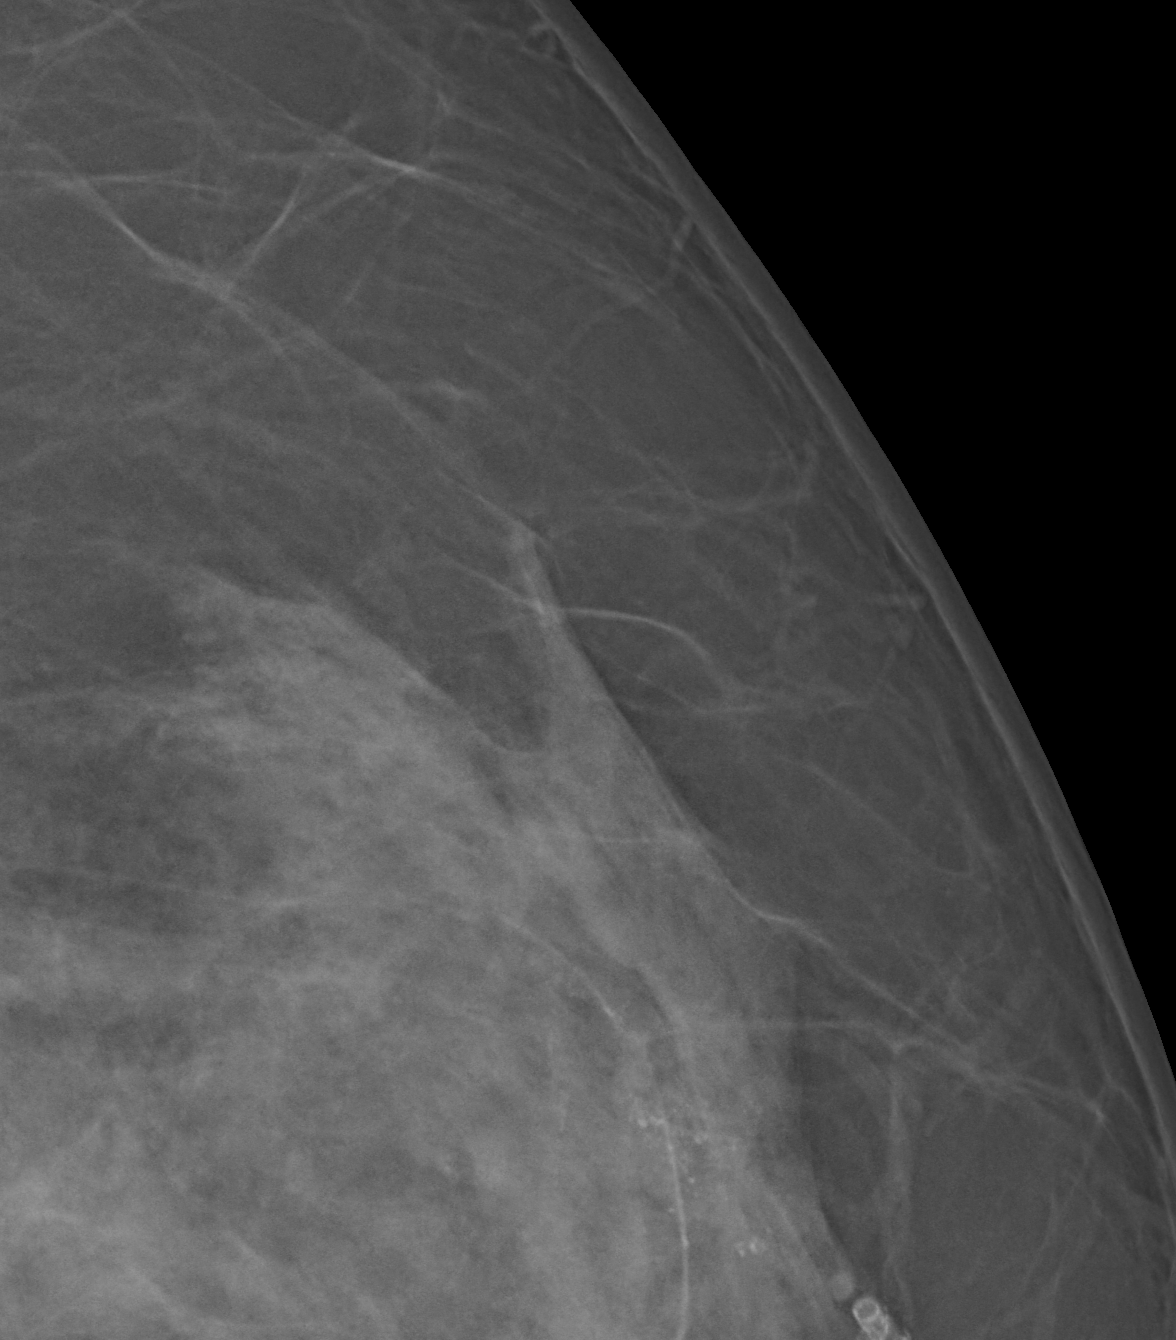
Close-up crop from a mammogram.
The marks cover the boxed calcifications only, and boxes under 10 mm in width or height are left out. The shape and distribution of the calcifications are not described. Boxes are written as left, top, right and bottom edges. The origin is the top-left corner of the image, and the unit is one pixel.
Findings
Marked: calcifications, at {"left": 594, "top": 1073, "right": 806, "bottom": 1296}.